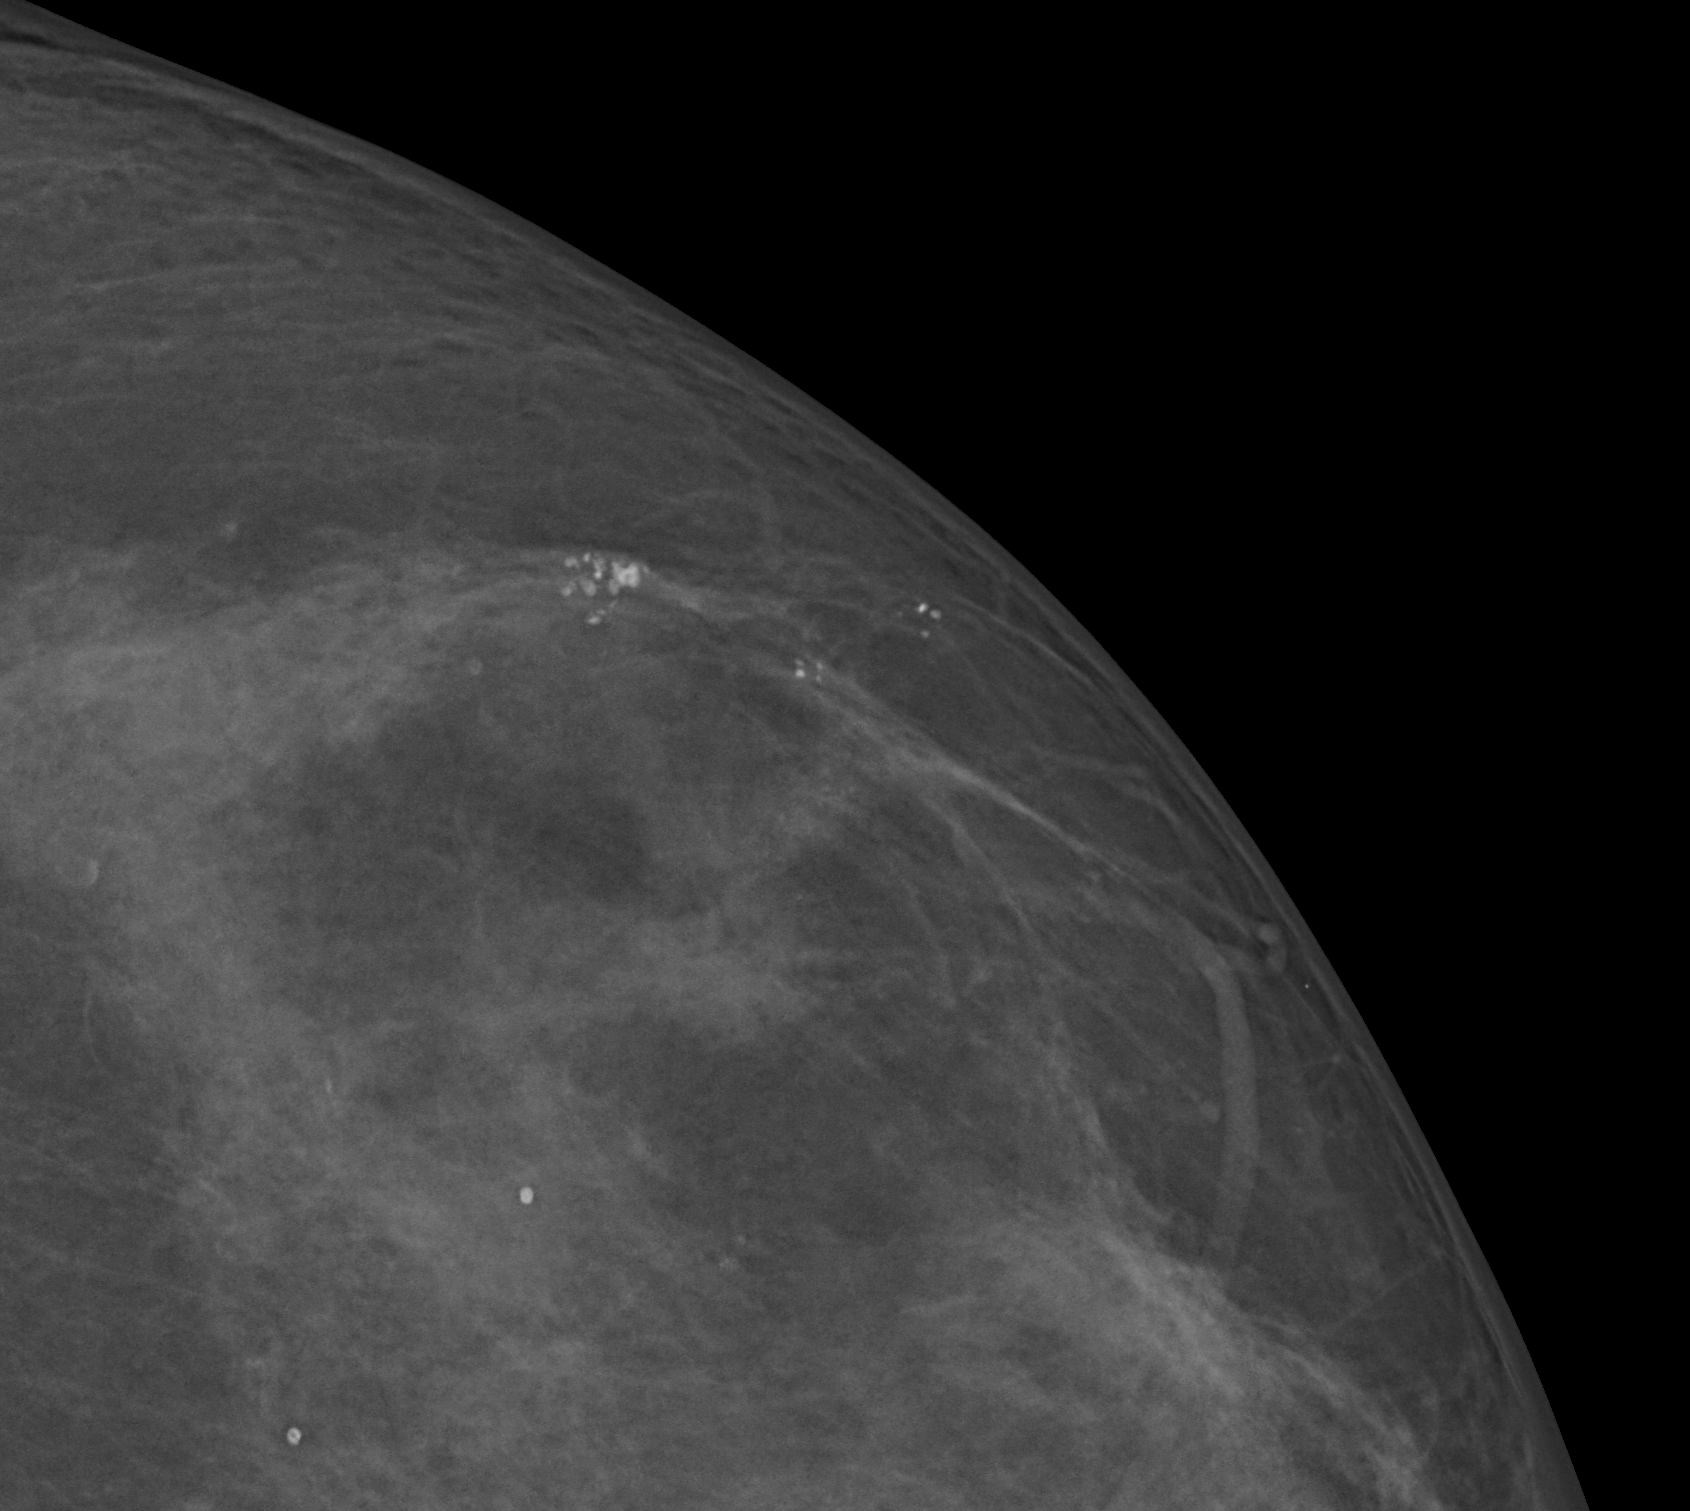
Close-up crop from a mammogram.
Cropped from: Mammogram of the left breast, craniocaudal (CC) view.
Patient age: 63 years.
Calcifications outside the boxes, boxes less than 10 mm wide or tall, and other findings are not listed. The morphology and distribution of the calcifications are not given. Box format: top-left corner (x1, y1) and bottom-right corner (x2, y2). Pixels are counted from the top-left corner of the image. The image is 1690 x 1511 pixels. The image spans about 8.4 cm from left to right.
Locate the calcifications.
In the image, one box marks calcifications, at {"x1": 459, "y1": 536, "x2": 896, "y2": 742}.
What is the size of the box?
The box measures about 22 x 10 mm (width x height).